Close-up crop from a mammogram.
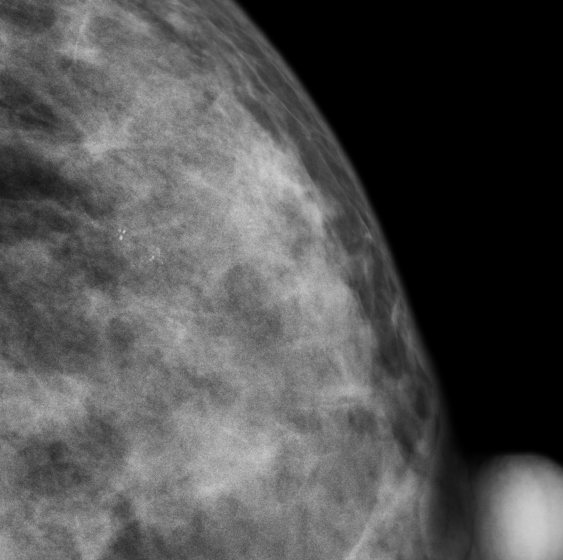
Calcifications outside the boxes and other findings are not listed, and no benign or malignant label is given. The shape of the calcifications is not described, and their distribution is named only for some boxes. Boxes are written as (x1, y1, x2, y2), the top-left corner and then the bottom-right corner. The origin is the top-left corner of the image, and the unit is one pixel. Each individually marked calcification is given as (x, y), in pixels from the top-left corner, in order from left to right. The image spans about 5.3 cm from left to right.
Marked: microcalcifications, at (79, 192, 178, 278).
The box measures about 9 x 8 mm (width x height).
5 individual microcalcifications are marked: (119, 230), (121, 237), (124, 231), (152, 257), (162, 262).